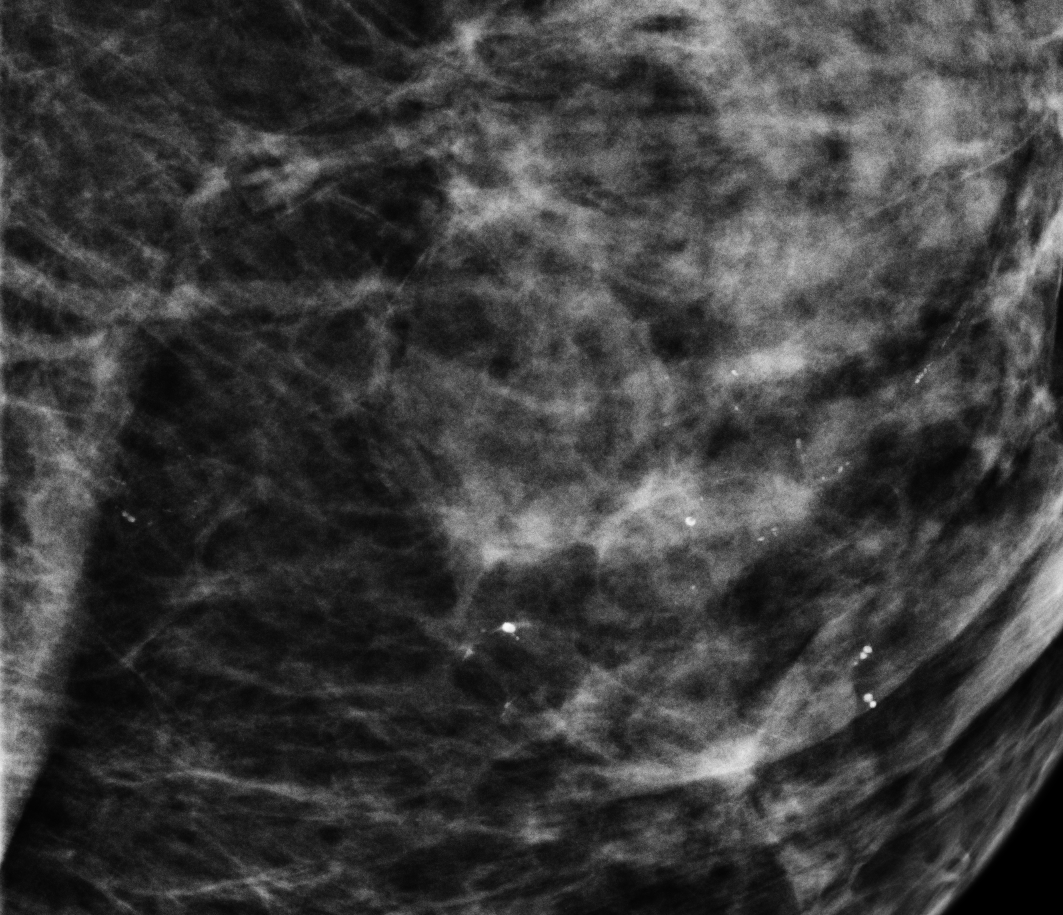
Close-up crop from a mammogram.
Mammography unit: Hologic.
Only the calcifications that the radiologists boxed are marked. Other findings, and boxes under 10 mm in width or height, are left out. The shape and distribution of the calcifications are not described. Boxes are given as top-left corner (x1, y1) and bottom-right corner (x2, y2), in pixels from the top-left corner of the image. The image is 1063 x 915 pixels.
Marked microcalcifications: (x1=34, y1=393, x2=278, y2=576); (x1=664, y1=288, x2=980, y2=556)